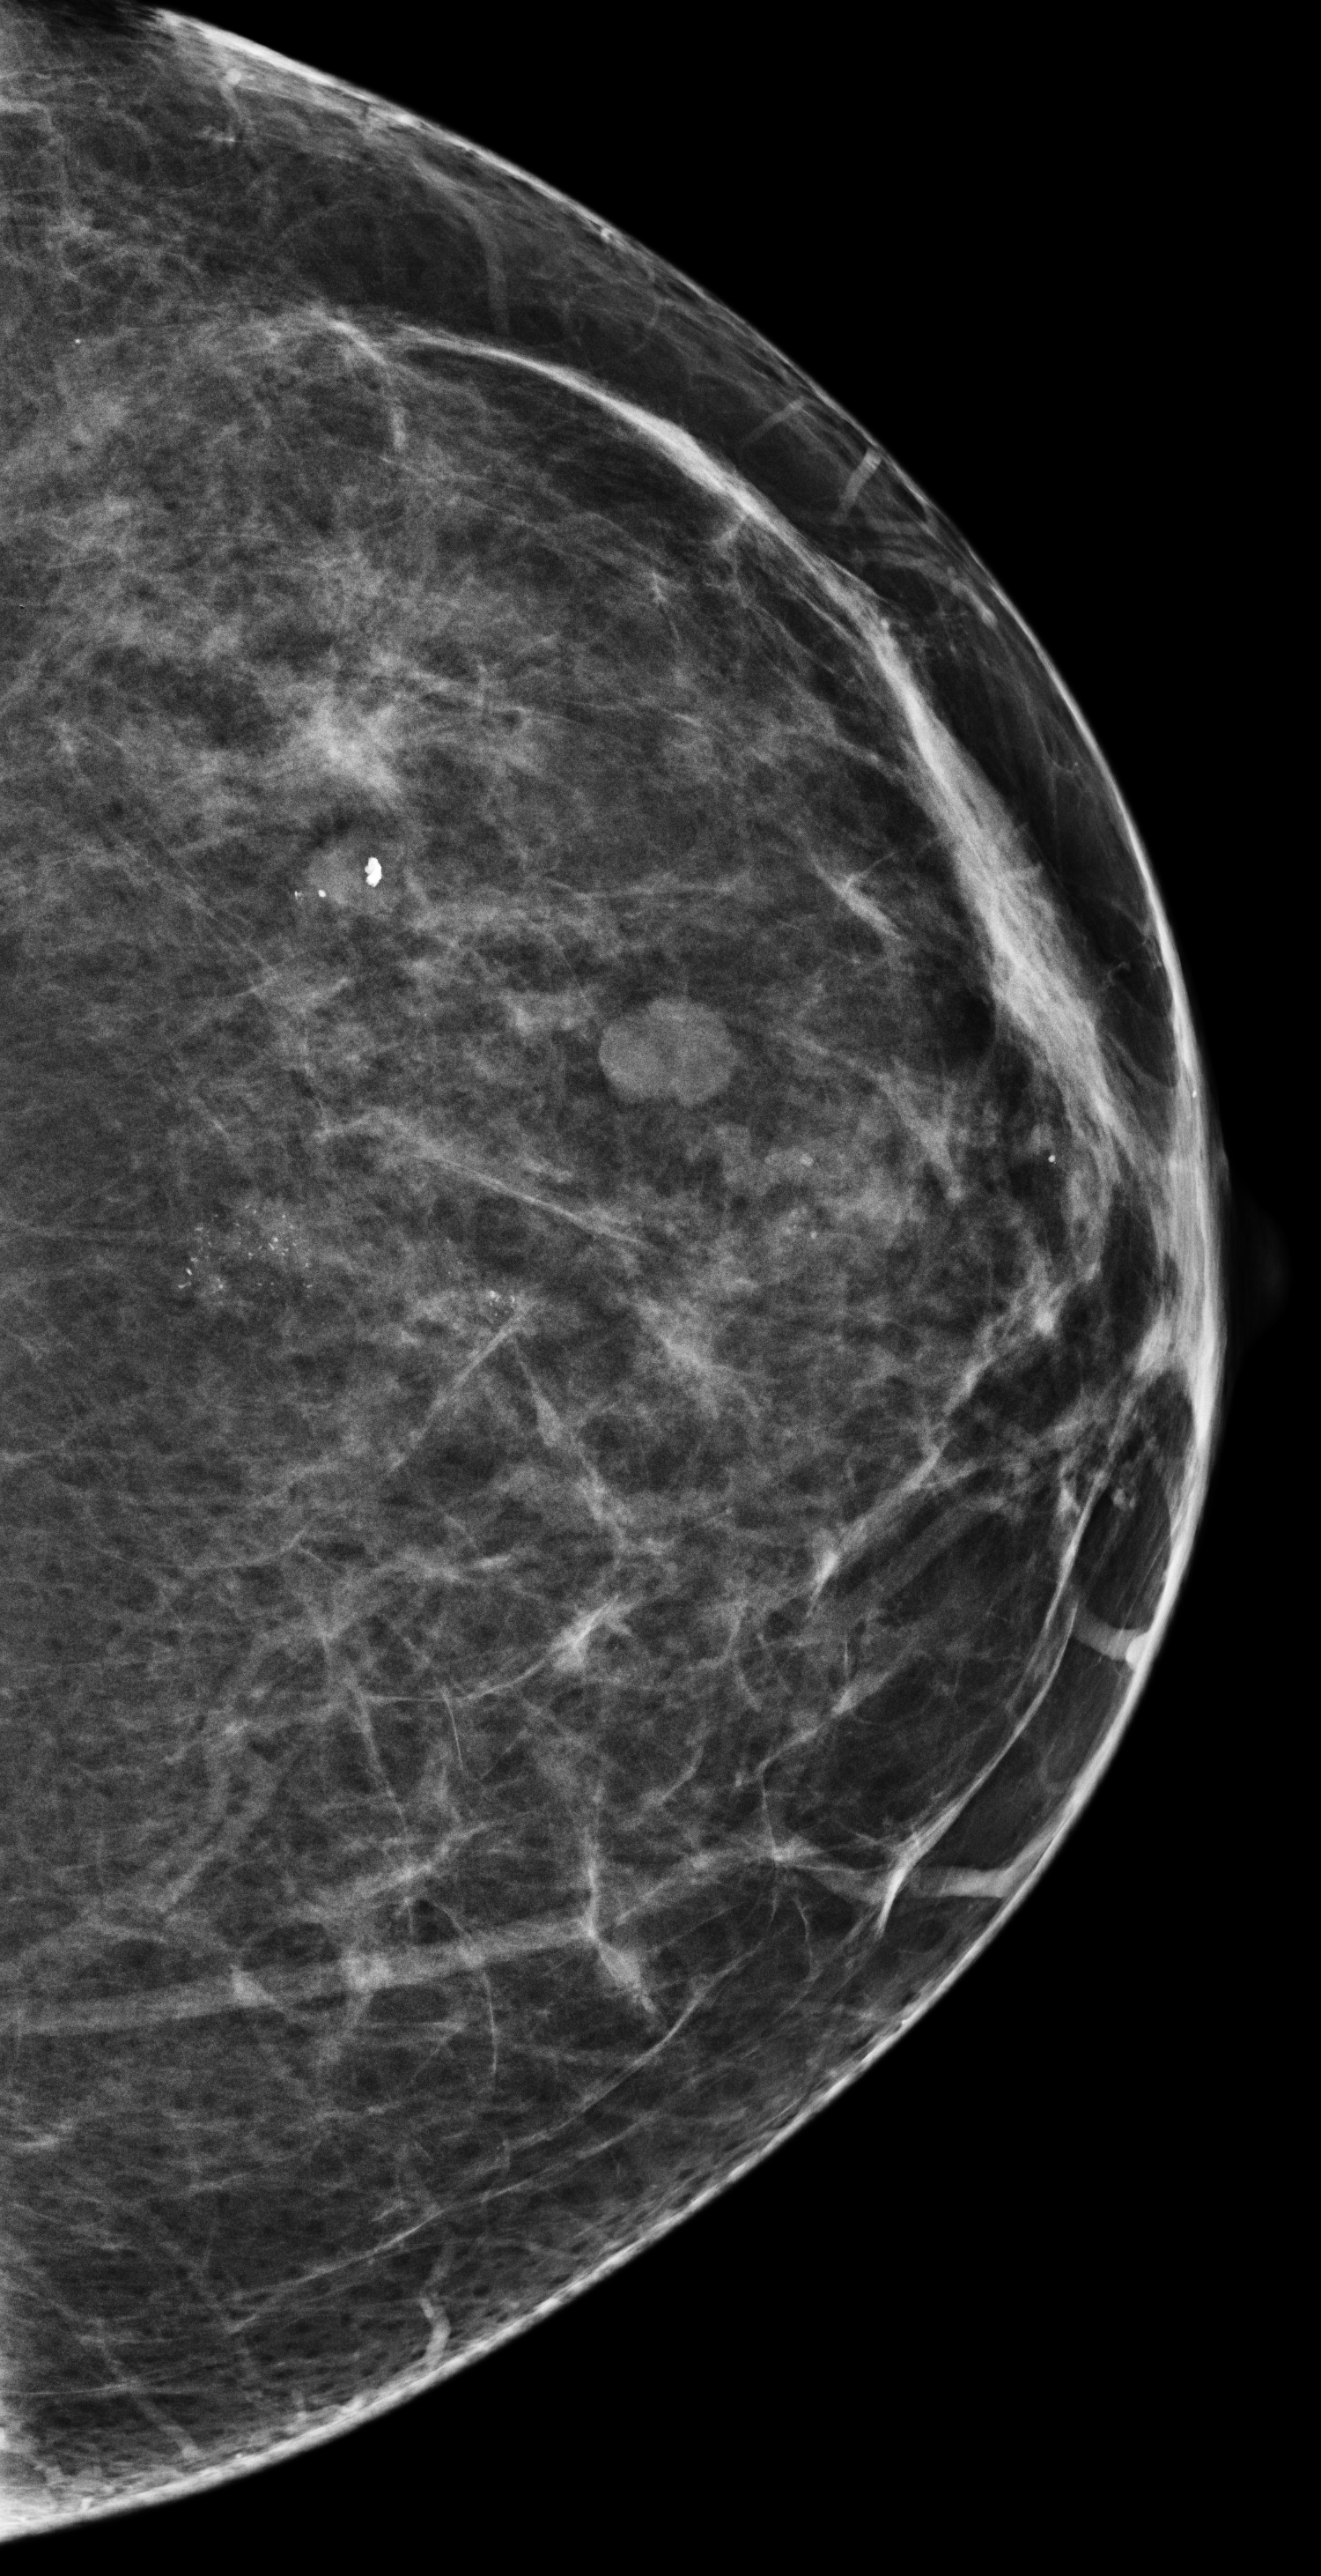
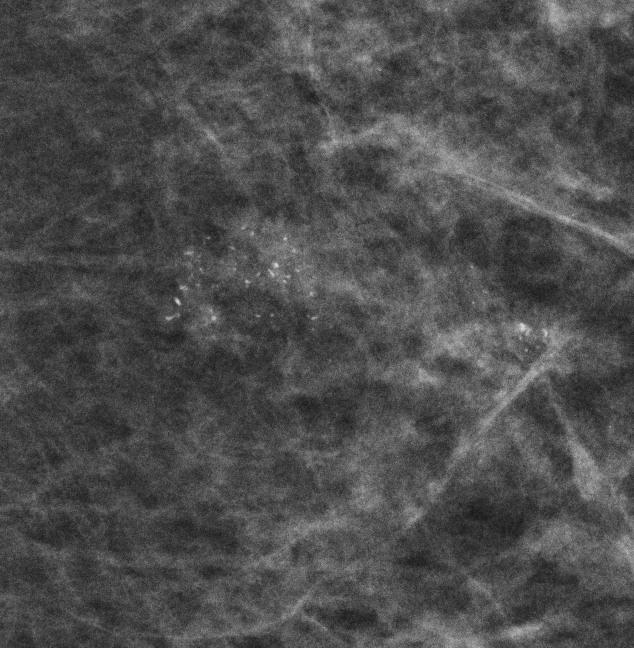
Mammogram of the left breast, craniocaudal view.
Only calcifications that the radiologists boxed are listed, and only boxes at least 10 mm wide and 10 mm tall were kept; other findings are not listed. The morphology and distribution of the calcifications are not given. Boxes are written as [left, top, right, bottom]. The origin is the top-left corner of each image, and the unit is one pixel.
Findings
Marked in image 1: calcifications, at [147, 1165, 348, 1341].
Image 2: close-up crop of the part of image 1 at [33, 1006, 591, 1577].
The marked calcifications lie within [130, 180, 358, 380] in image 2.